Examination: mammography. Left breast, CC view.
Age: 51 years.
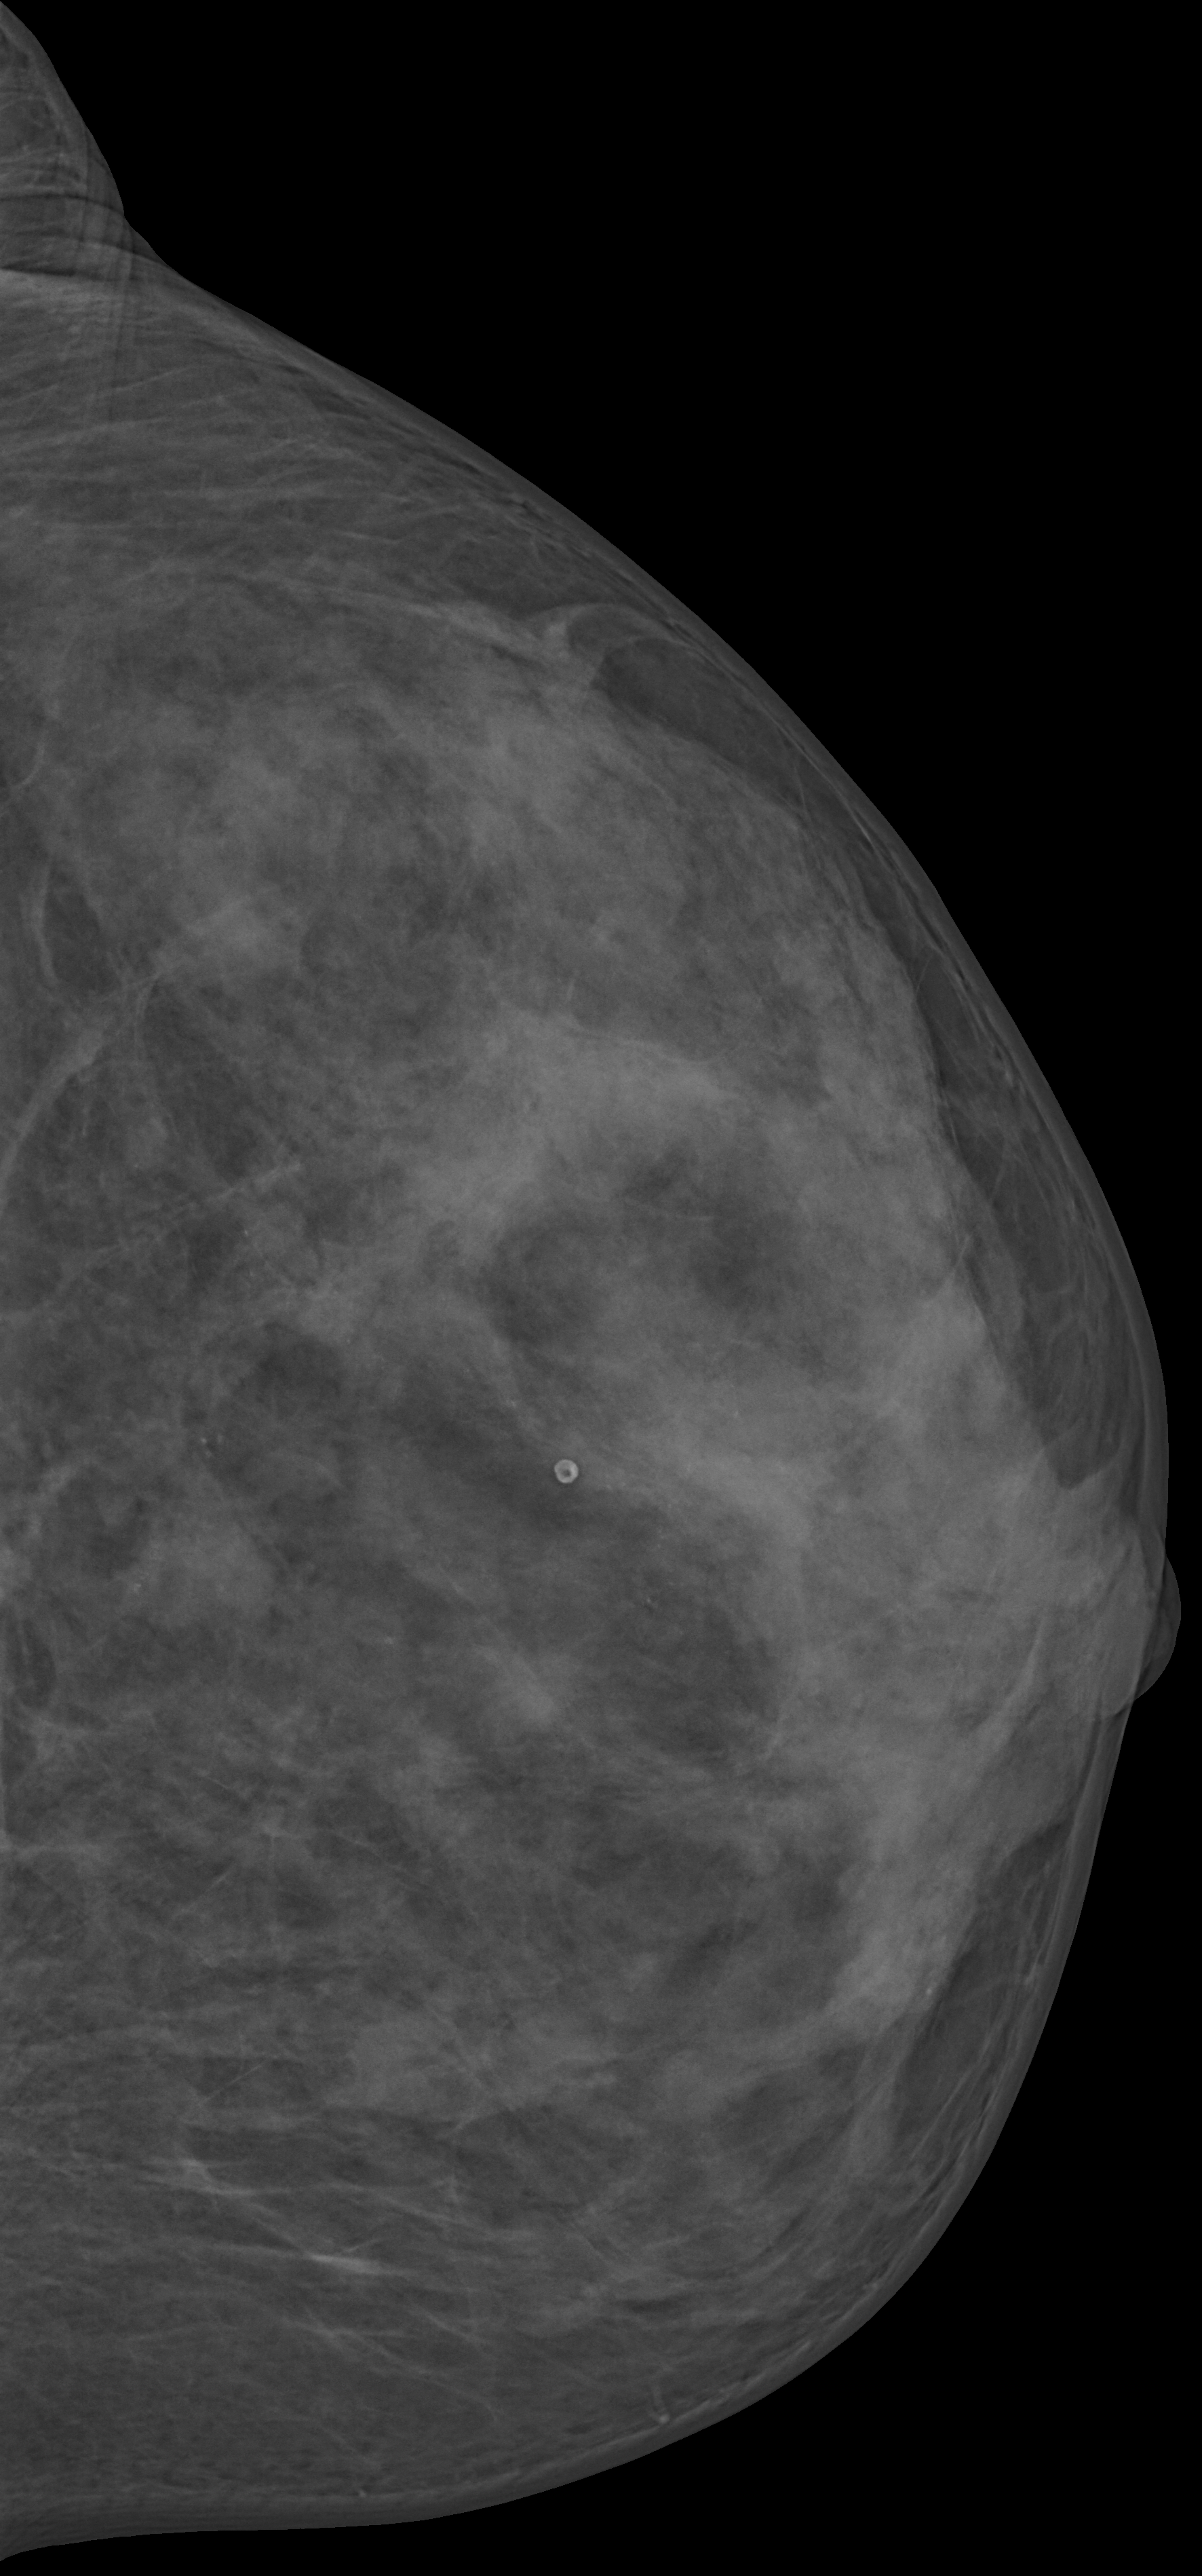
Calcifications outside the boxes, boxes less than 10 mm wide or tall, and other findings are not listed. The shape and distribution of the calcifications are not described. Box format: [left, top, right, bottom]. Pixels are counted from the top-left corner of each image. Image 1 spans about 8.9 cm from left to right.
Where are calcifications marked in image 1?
Calcifications are marked in image 1 (one box): [115, 1197, 395, 1619].
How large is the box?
Size of the box: about 21 x 31 mm (width x height).
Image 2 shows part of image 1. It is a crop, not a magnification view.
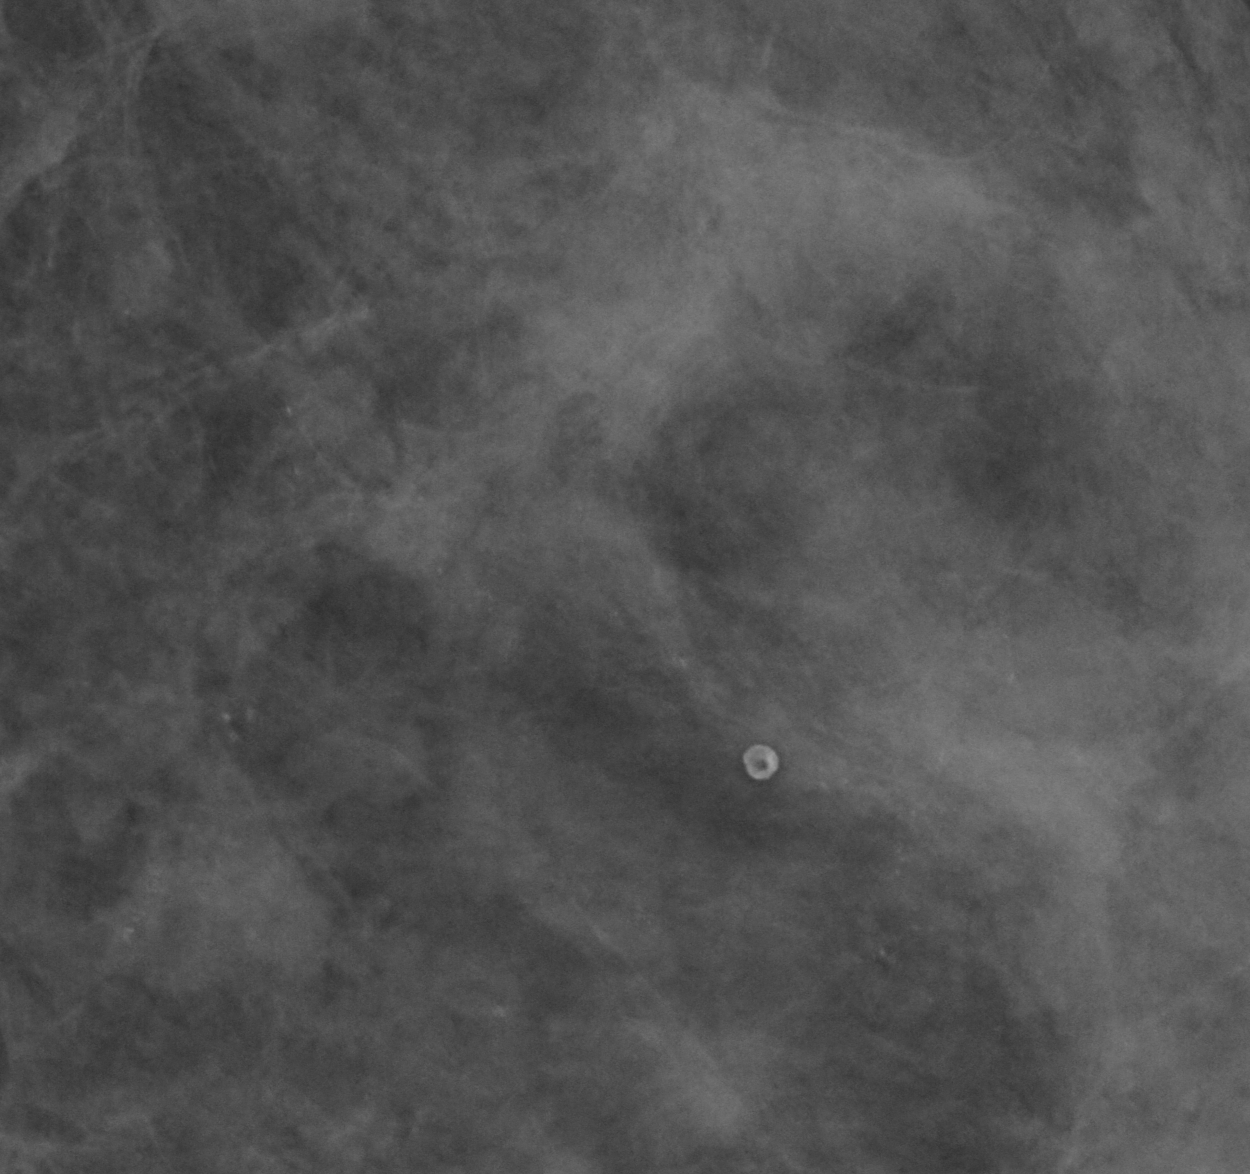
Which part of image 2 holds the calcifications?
In image 2, one box marks calcifications, at [96, 358, 509, 980].